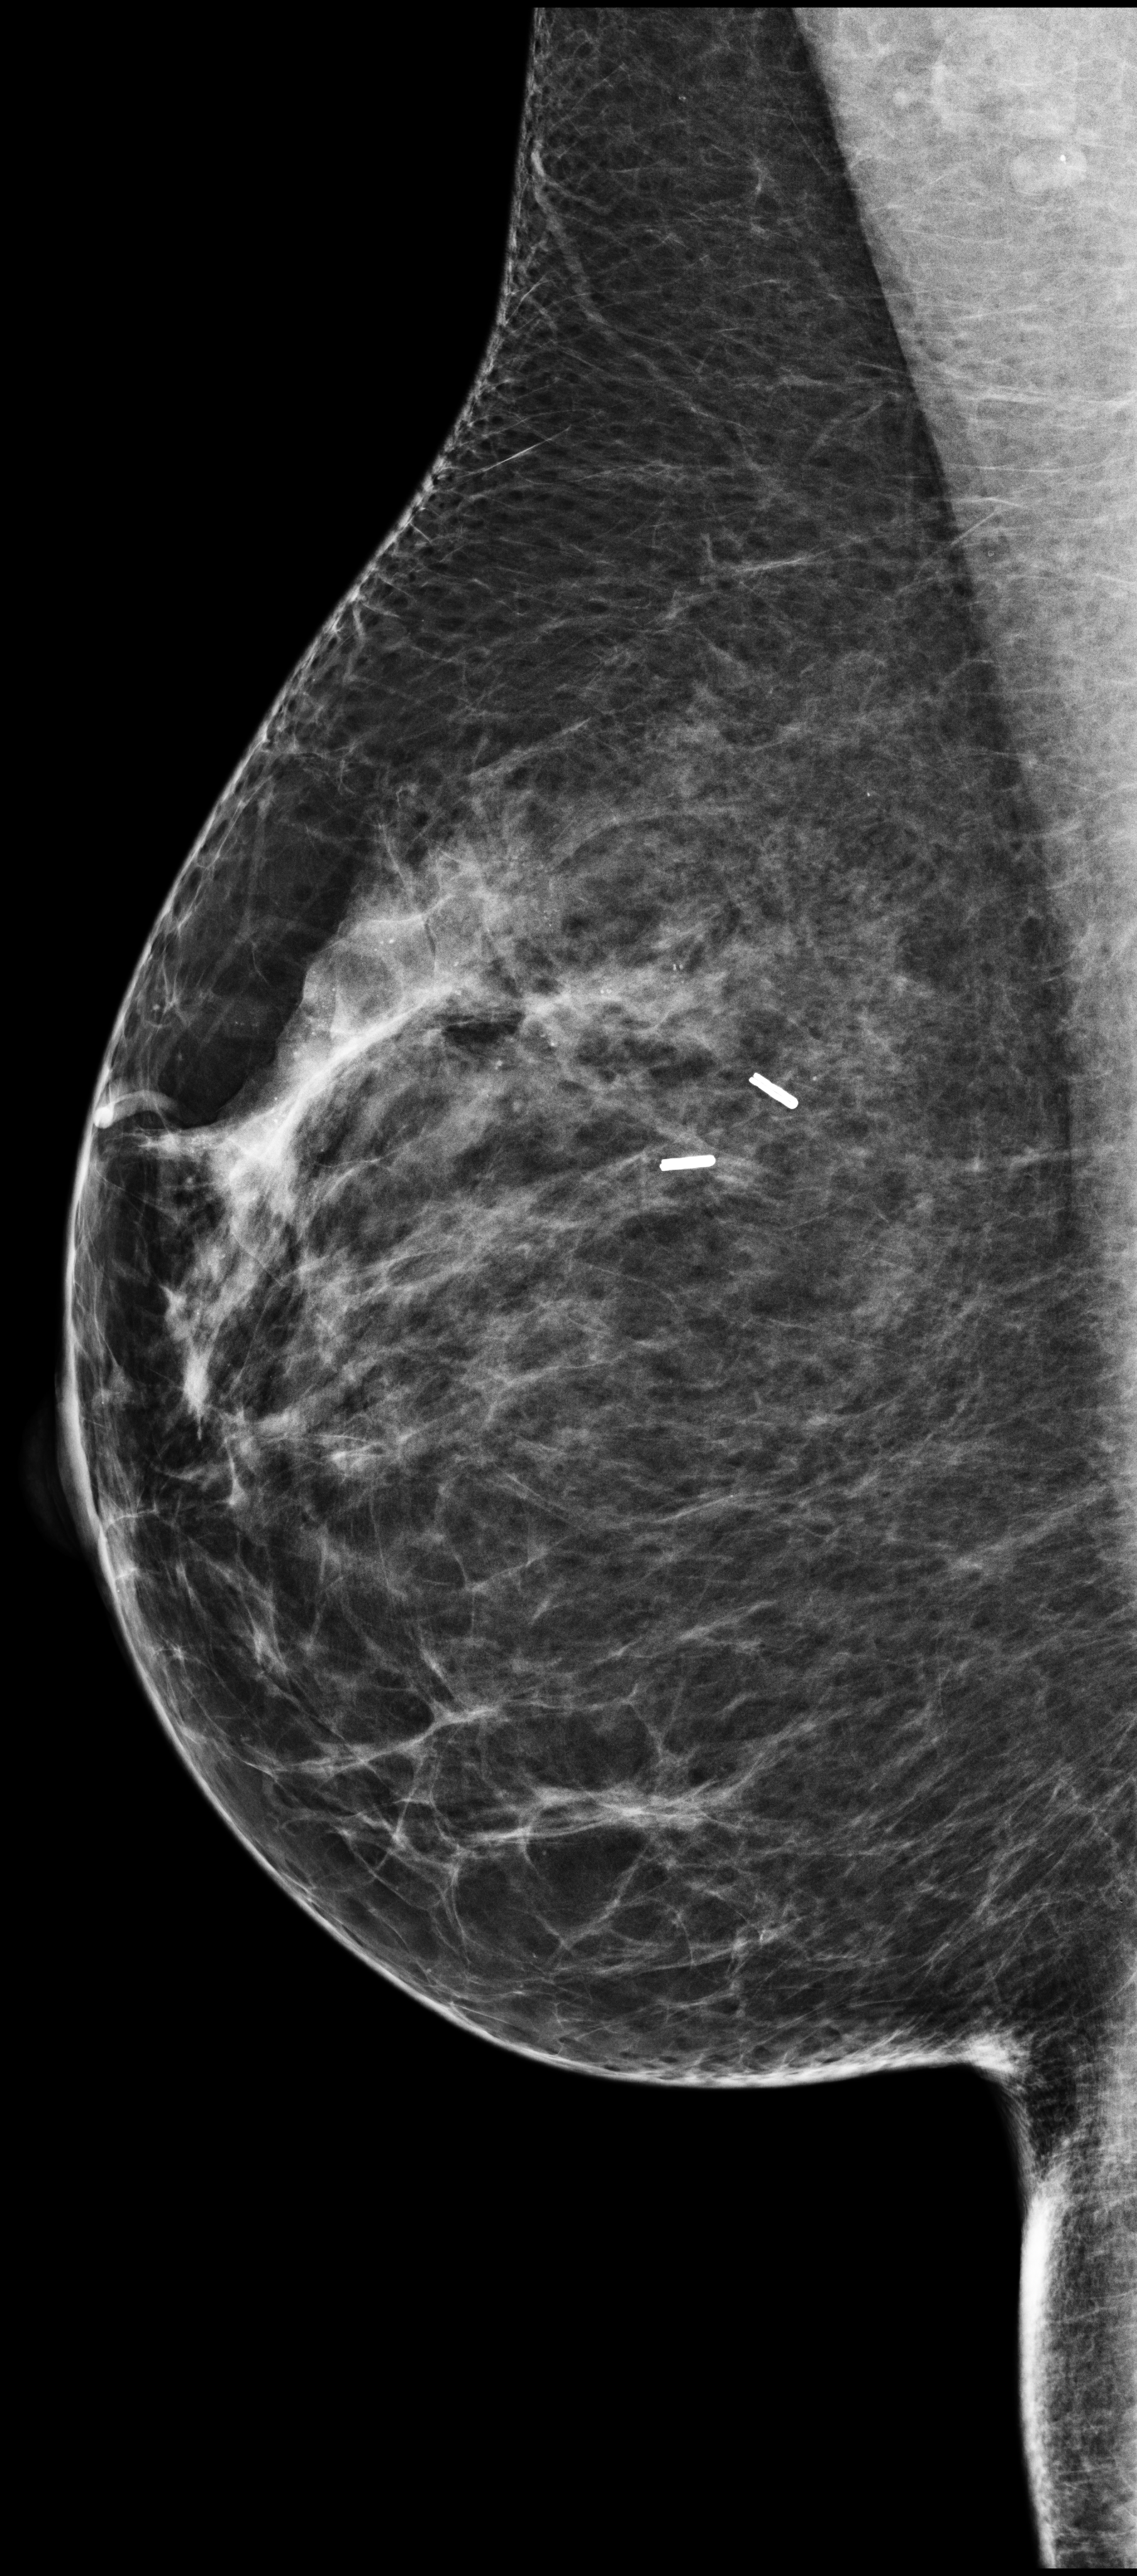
Right MLO mammogram.
Mammography unit: Hologic.
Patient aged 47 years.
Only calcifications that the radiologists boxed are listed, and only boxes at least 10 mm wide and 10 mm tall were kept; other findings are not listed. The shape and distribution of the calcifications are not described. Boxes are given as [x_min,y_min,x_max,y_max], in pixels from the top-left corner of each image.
The radiologists marked microcalcifications in image 1: [272,886,719,1114].
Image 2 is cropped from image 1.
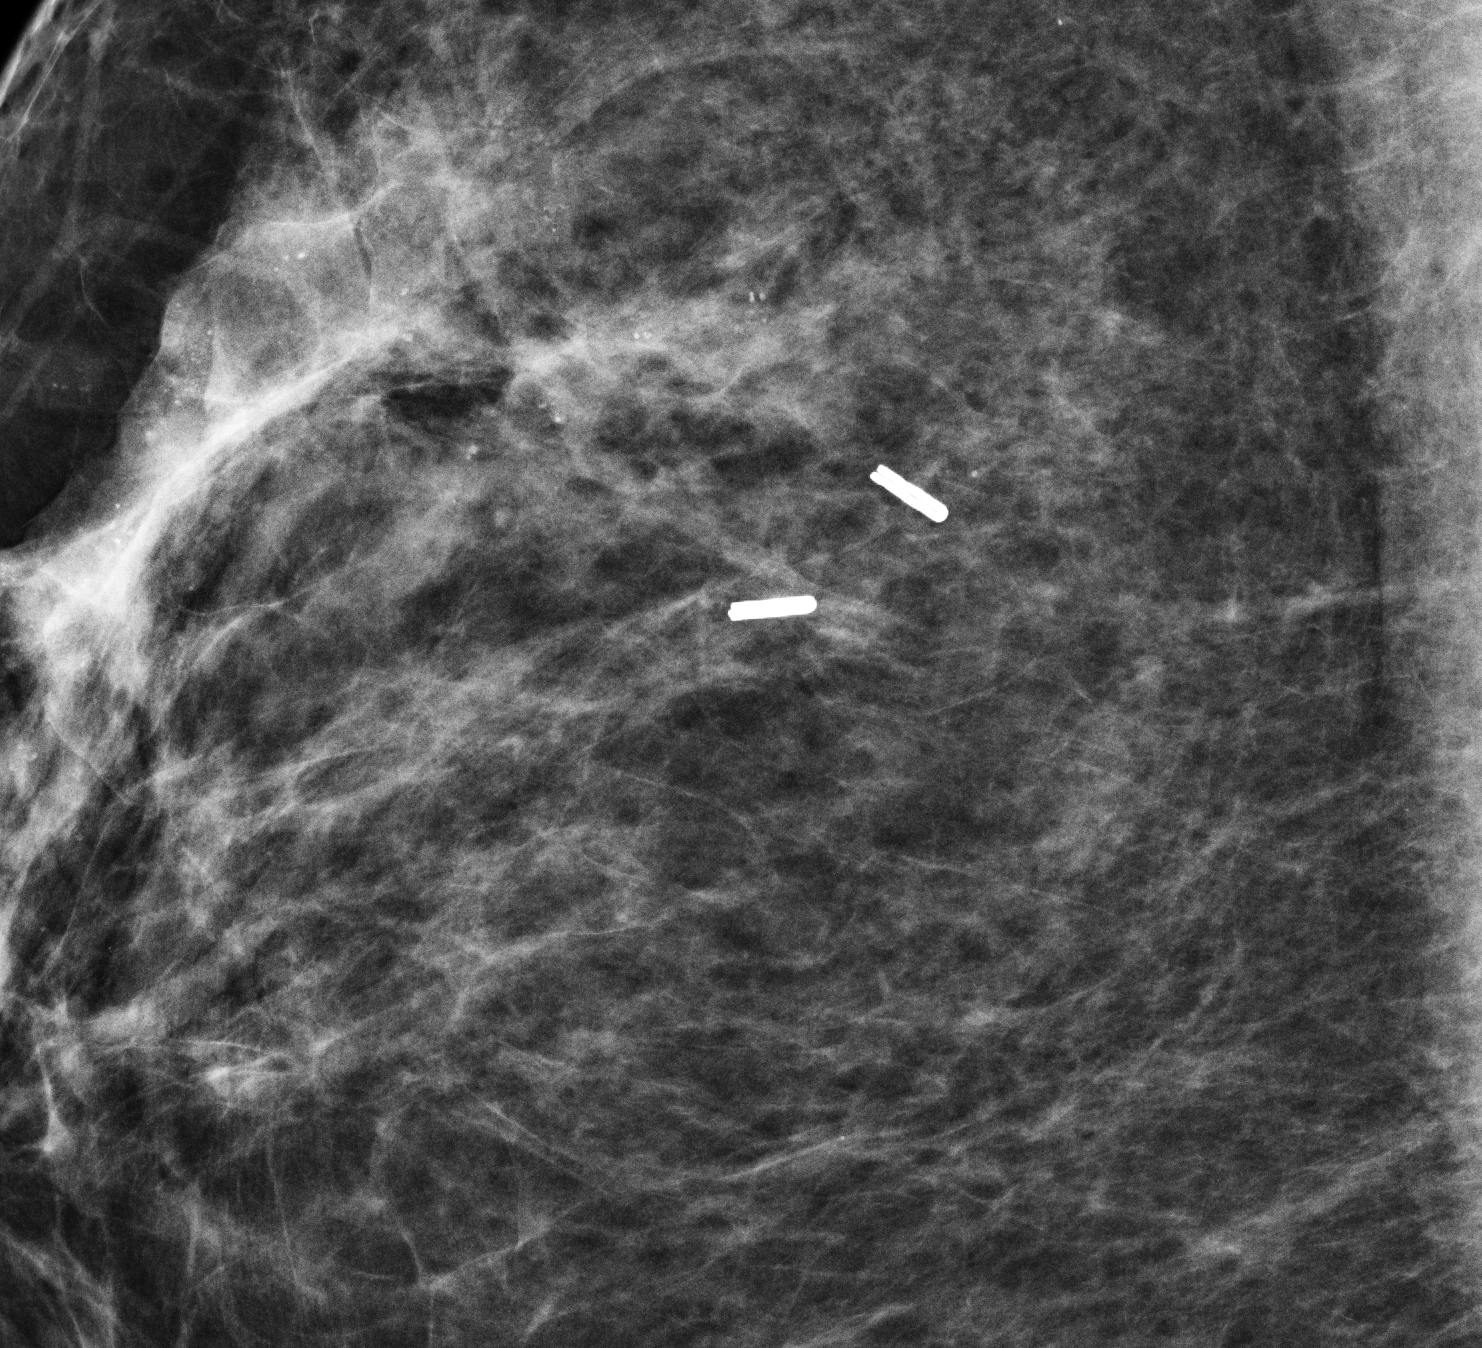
The radiologists marked microcalcifications in image 2: [111,168,822,531].